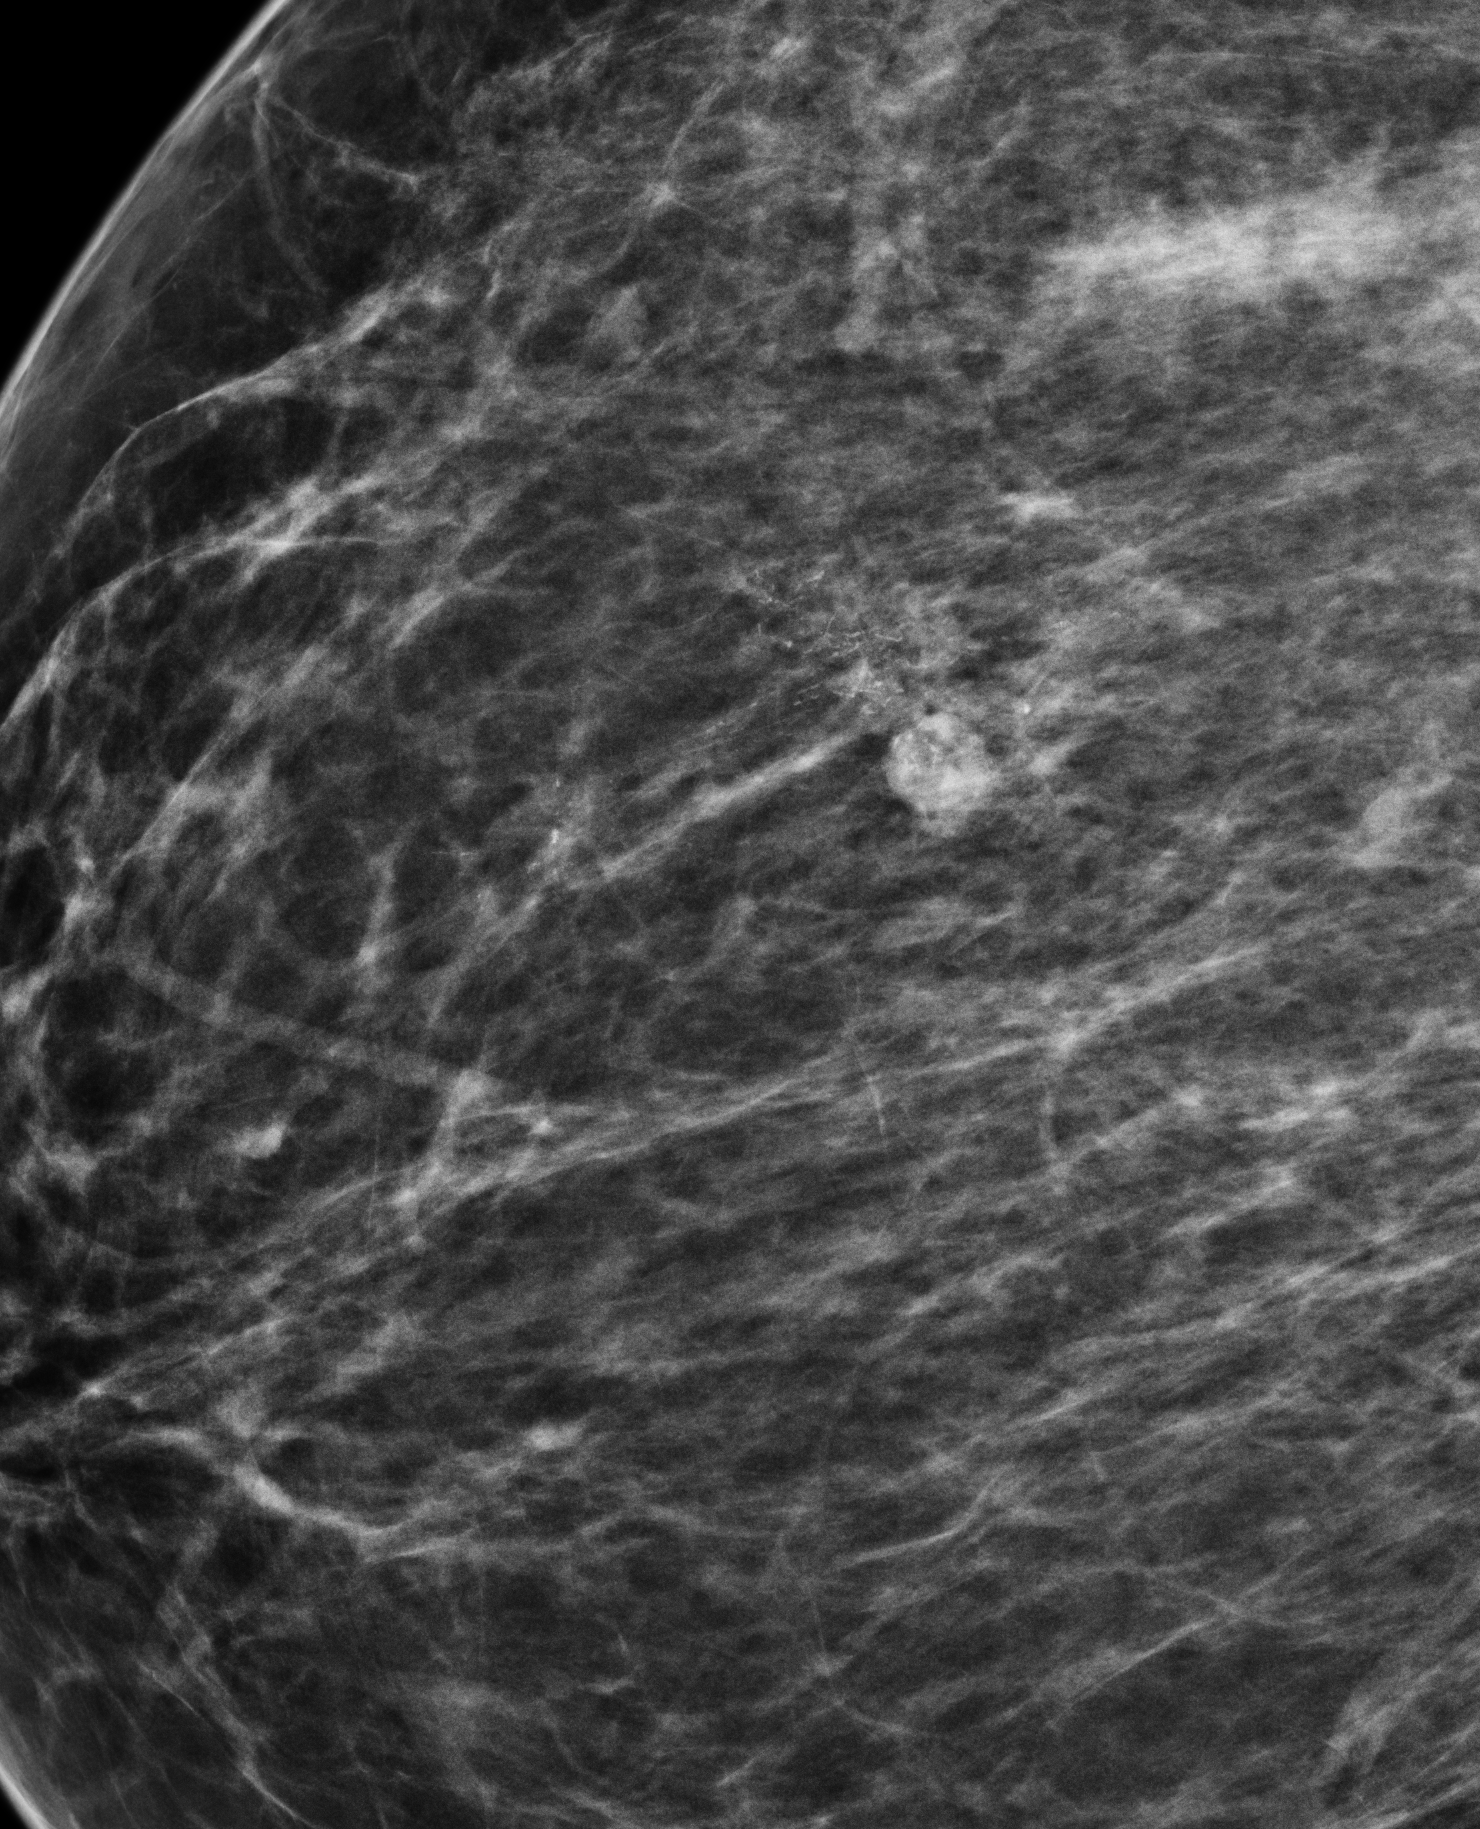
Close-up crop from a mammogram.
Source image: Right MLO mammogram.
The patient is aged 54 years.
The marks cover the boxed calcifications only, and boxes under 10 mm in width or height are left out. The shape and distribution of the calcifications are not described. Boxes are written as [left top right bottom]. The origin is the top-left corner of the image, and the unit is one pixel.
In the image, two boxes mark microcalcifications, at [457 766 630 950] and [671 573 987 798].